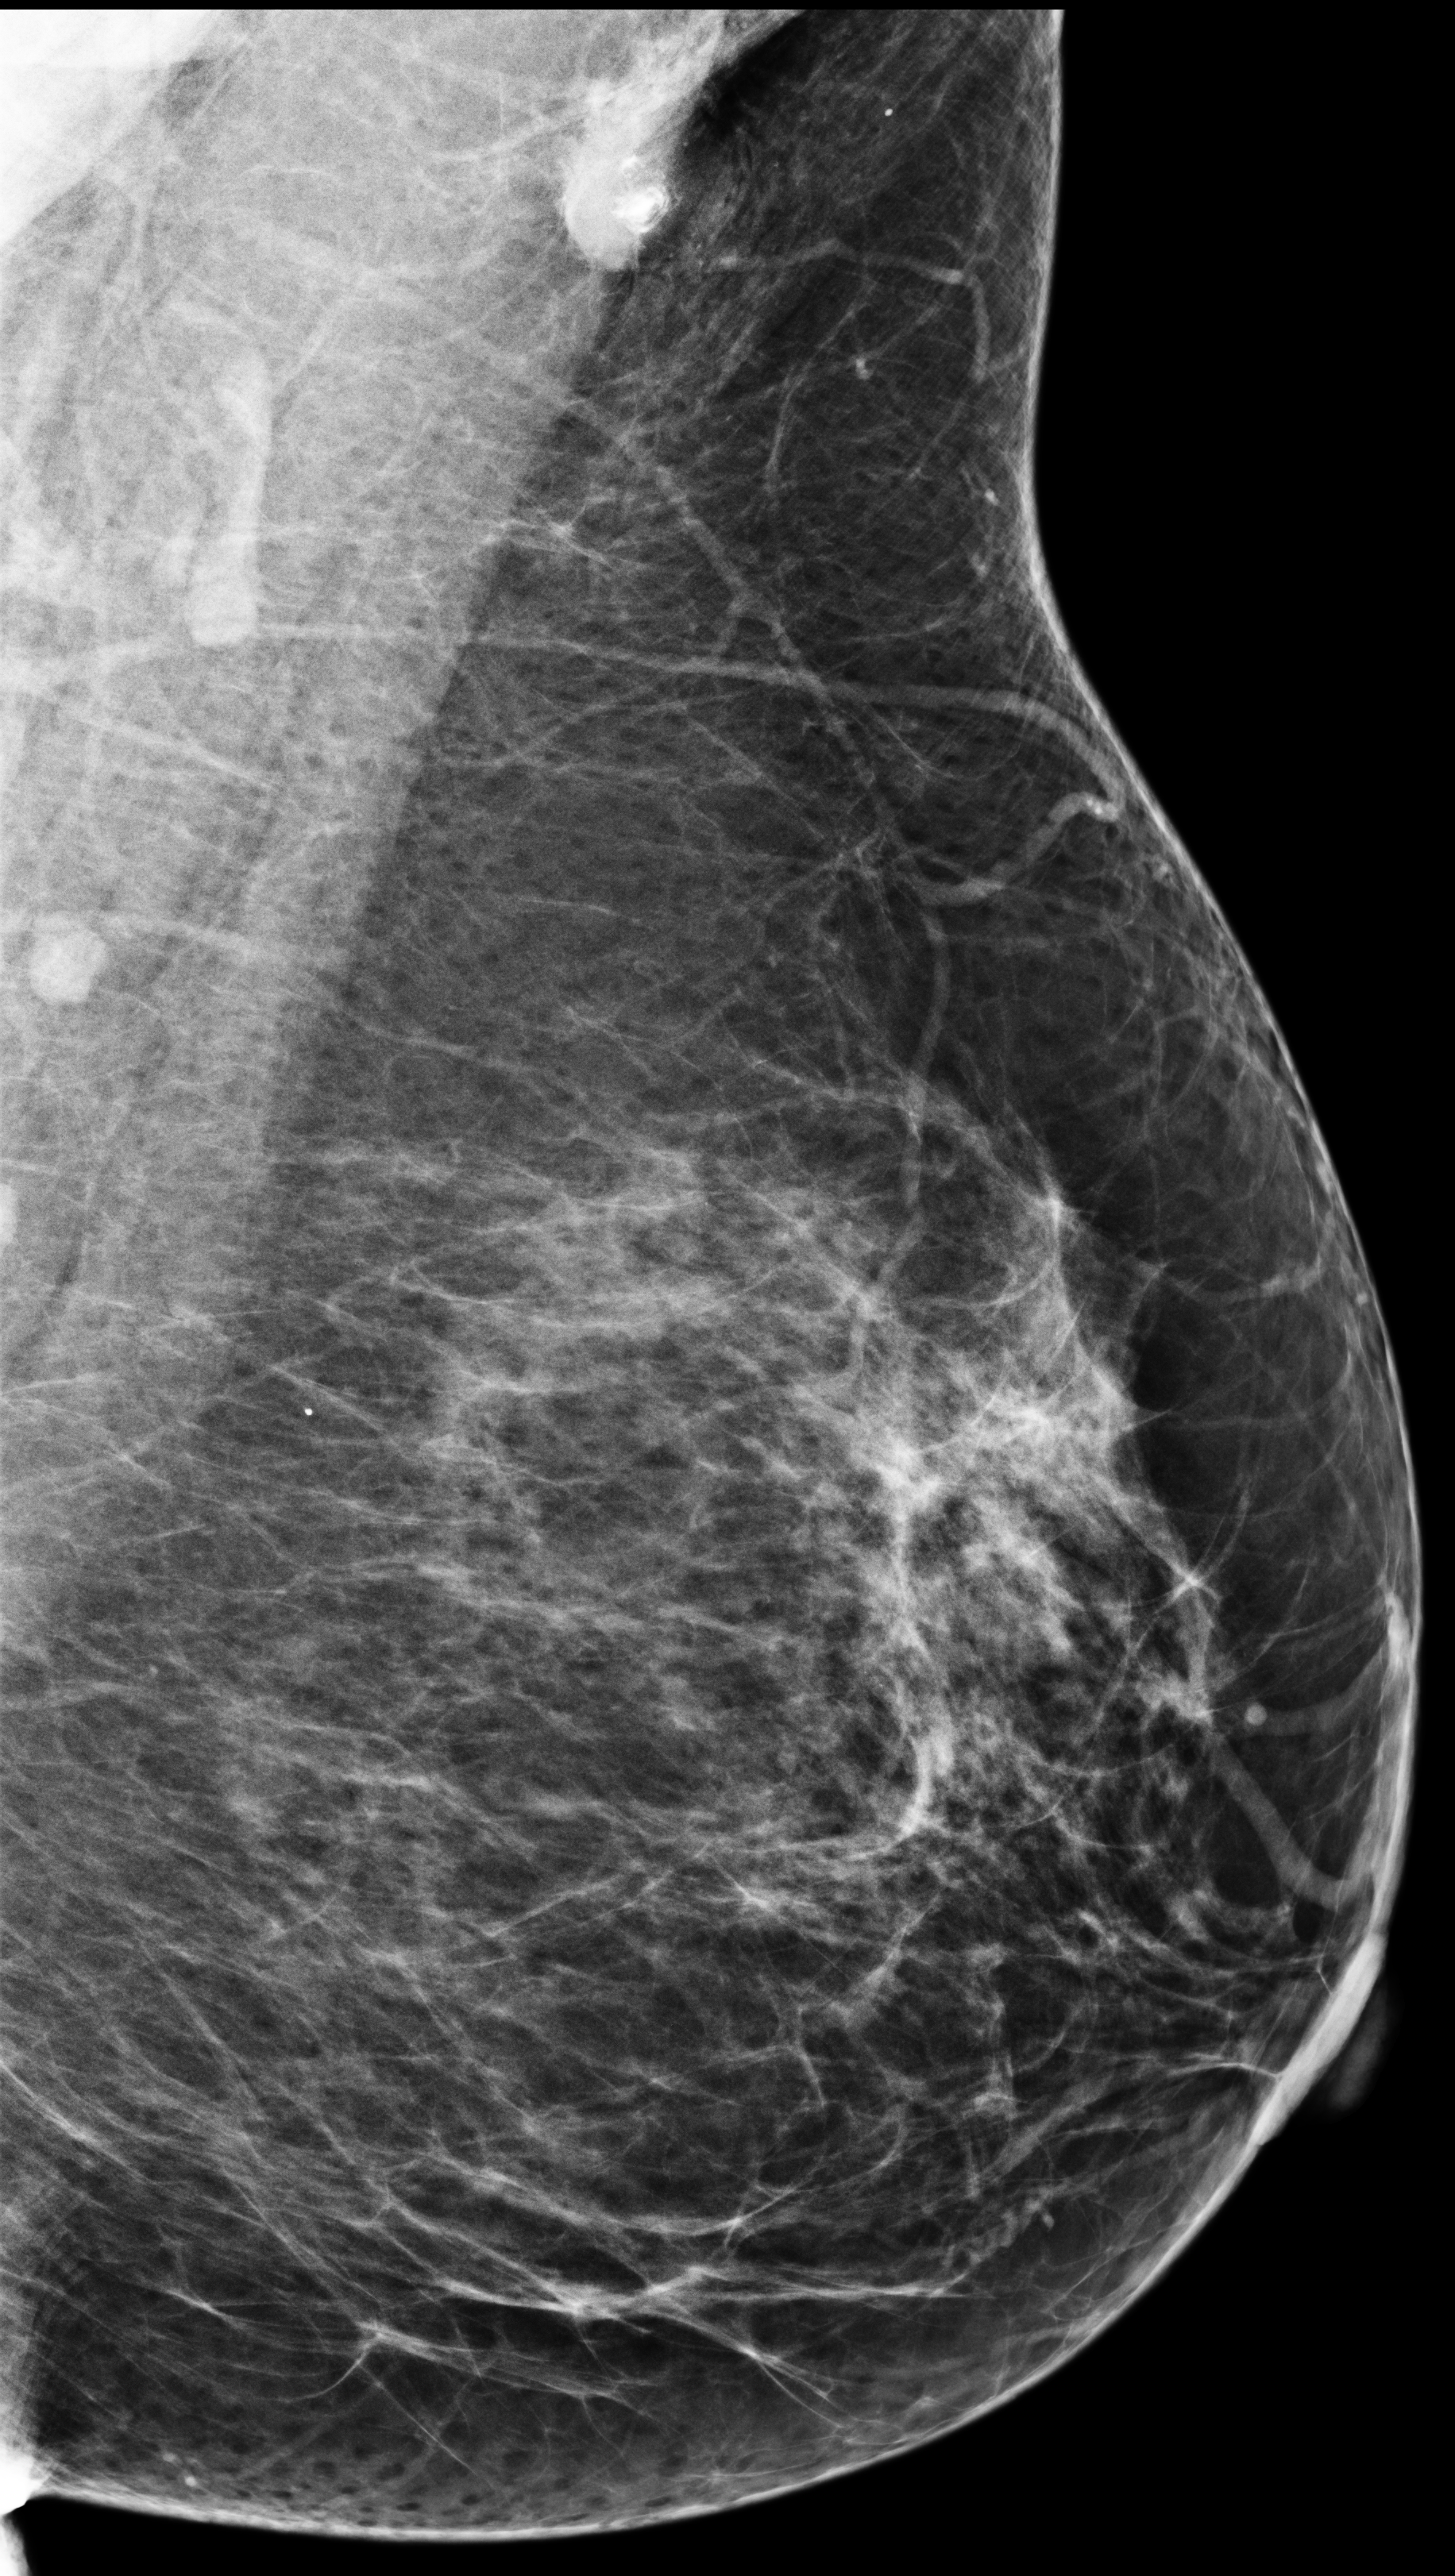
Mammogram of the left breast, mediolateral oblique (MLO) view.
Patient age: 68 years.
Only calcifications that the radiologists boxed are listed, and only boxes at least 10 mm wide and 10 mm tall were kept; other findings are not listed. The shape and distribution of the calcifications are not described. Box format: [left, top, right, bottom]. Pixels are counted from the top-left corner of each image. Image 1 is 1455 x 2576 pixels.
Marked in image 1: calcifications, at [851, 1563, 965, 1748].
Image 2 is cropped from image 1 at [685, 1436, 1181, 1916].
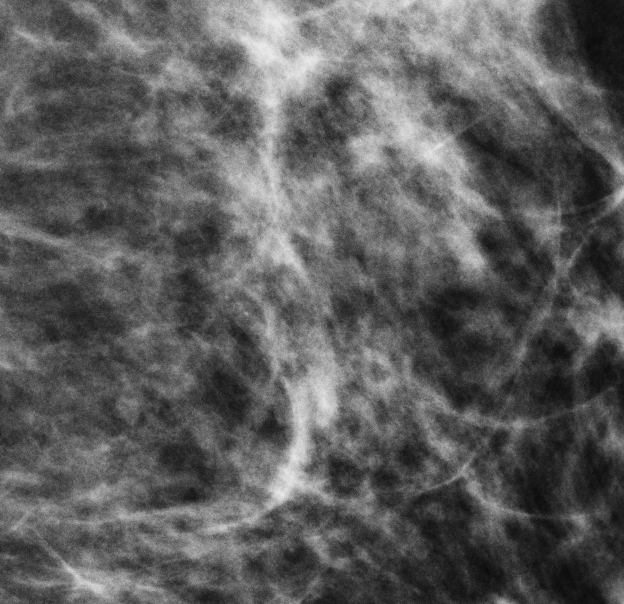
In image 2, one box marks calcifications, at [208, 159, 352, 392].